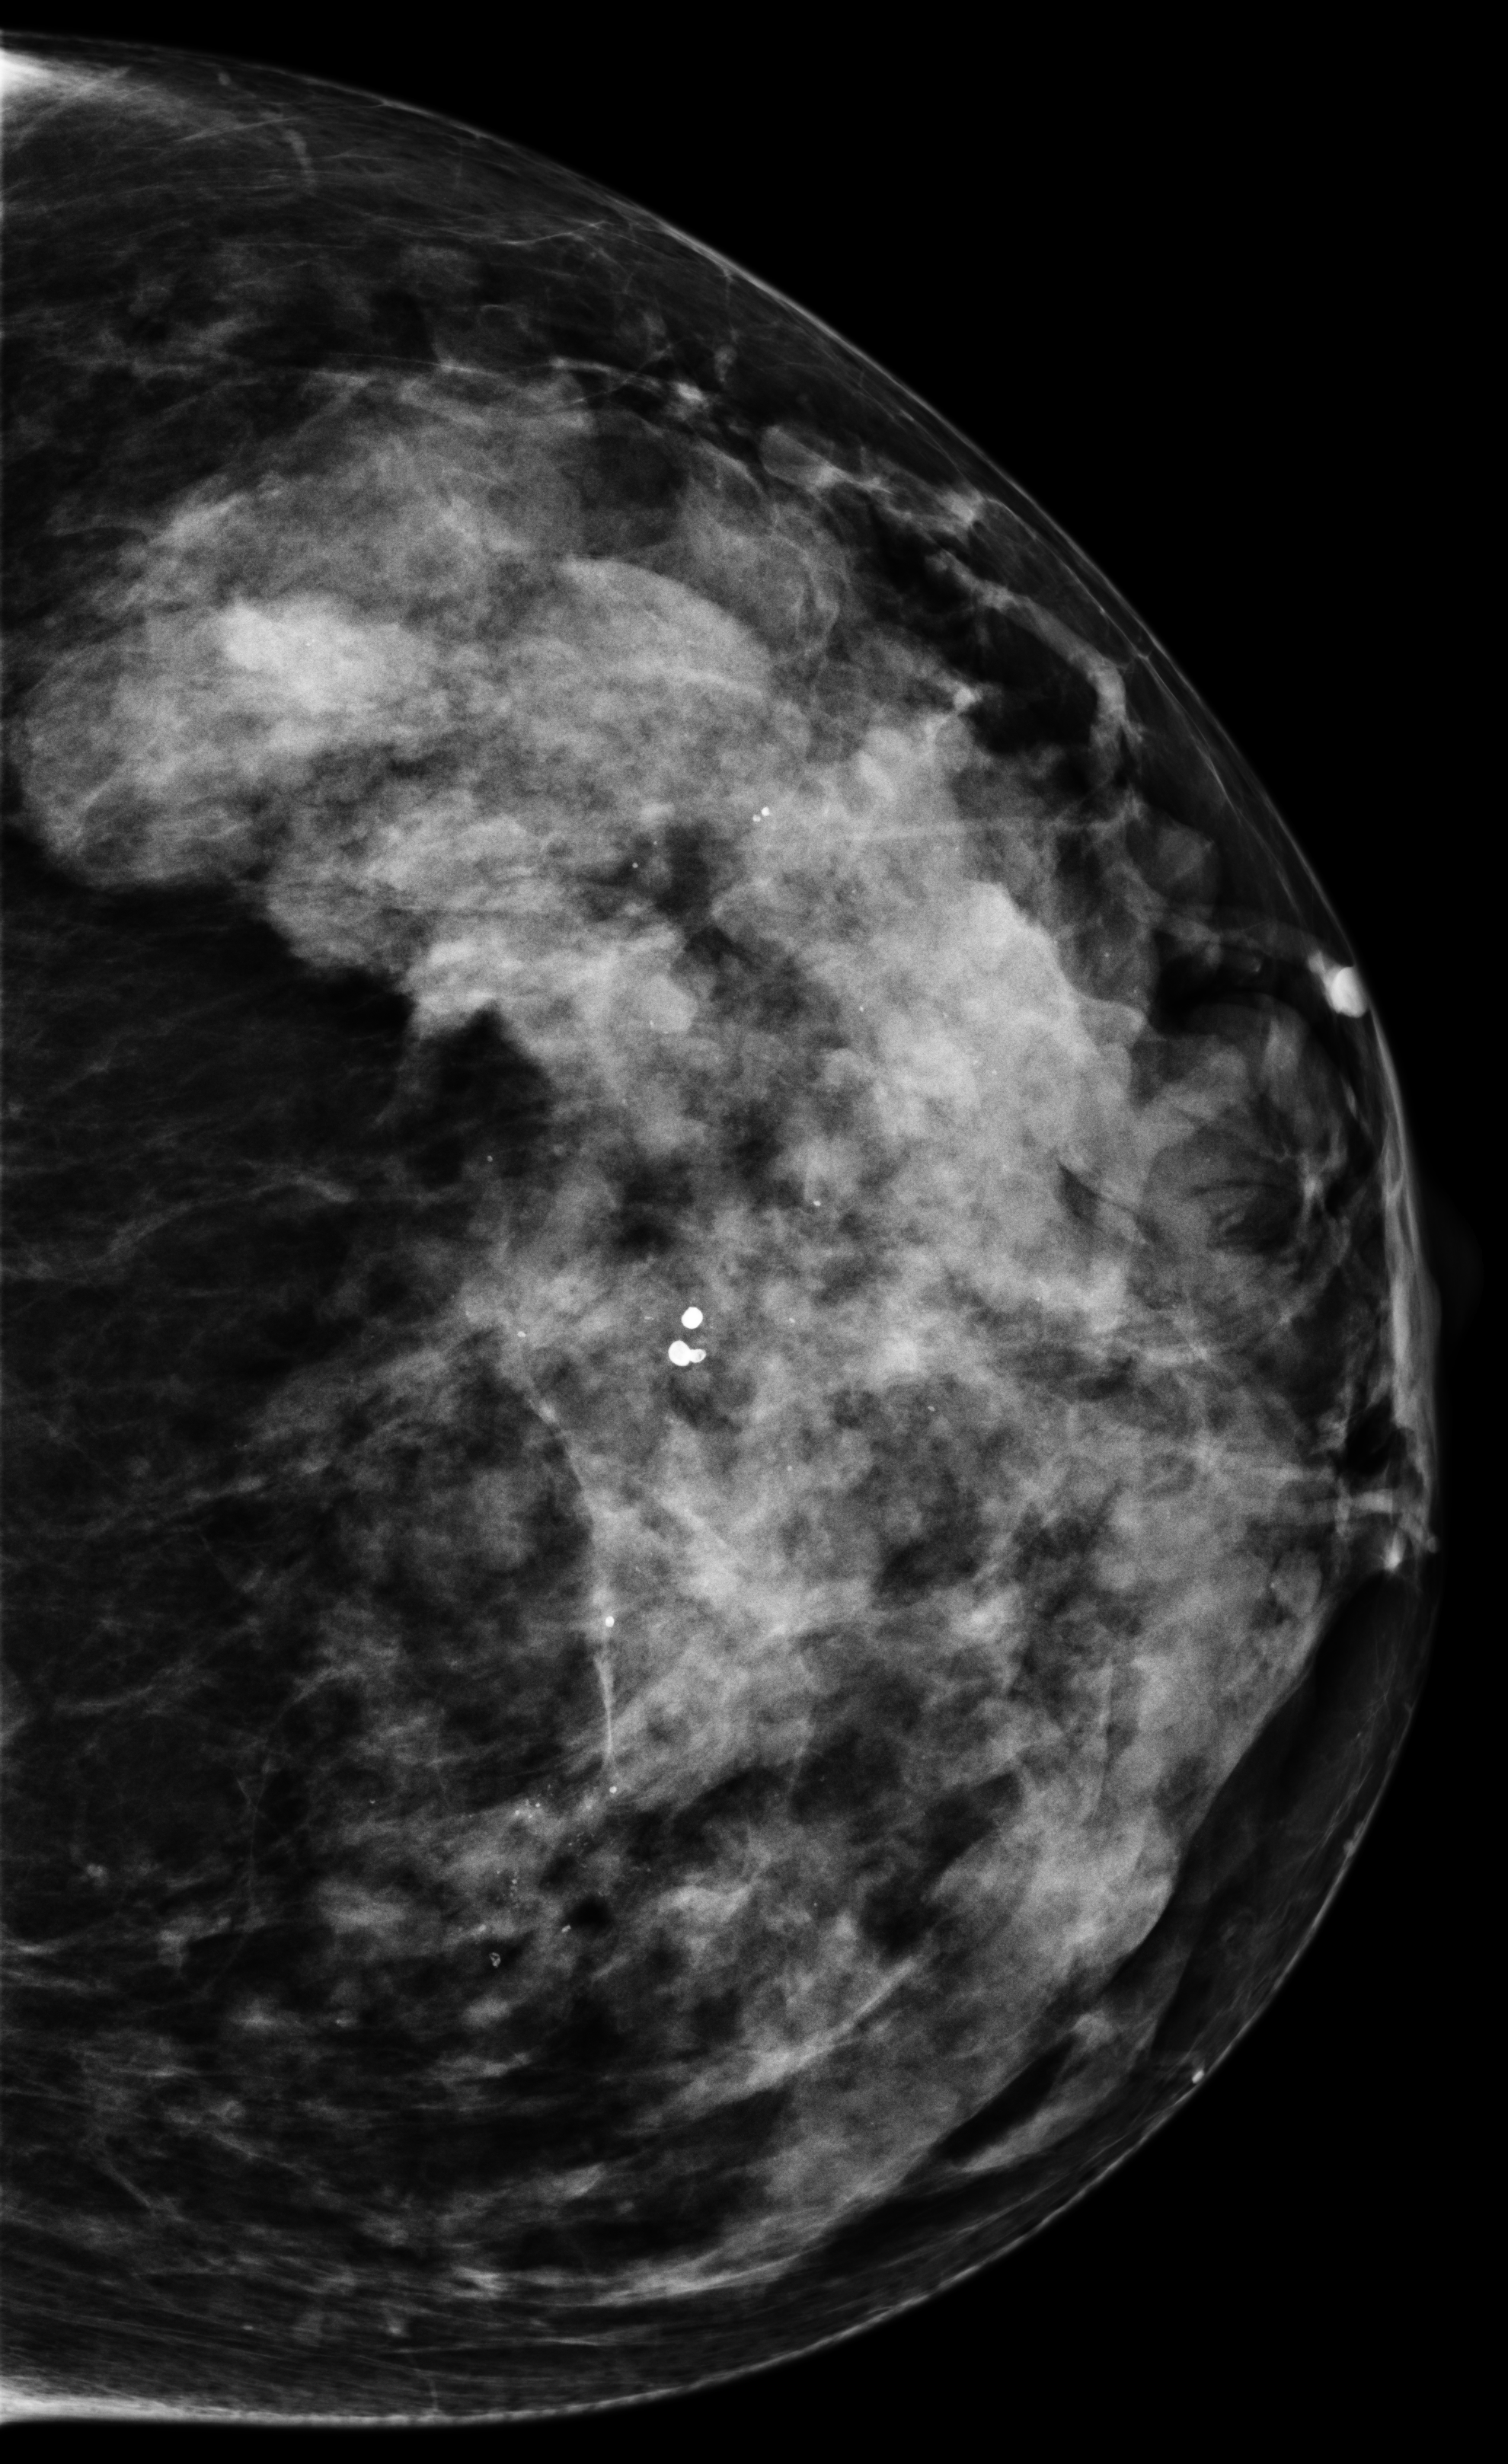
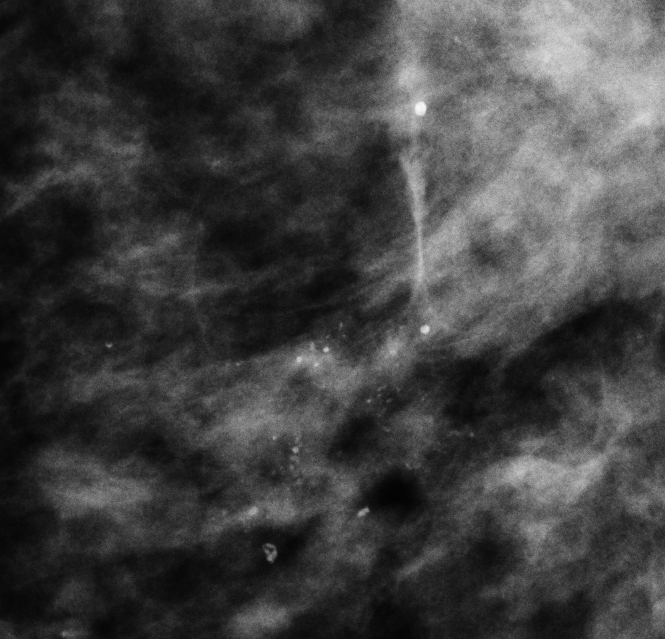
Examination: mammography. Left breast, CC view.
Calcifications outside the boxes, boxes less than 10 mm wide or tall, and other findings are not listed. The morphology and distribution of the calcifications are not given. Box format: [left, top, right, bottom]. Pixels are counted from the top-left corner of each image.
In image 1, two boxes mark microcalcifications, at [363, 1747, 631, 1975] and [422, 1763, 636, 1972].
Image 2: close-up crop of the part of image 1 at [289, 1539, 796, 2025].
In image 2, the boxes around the marked calcifications lie at [97, 274, 449, 573] and [174, 295, 455, 569].